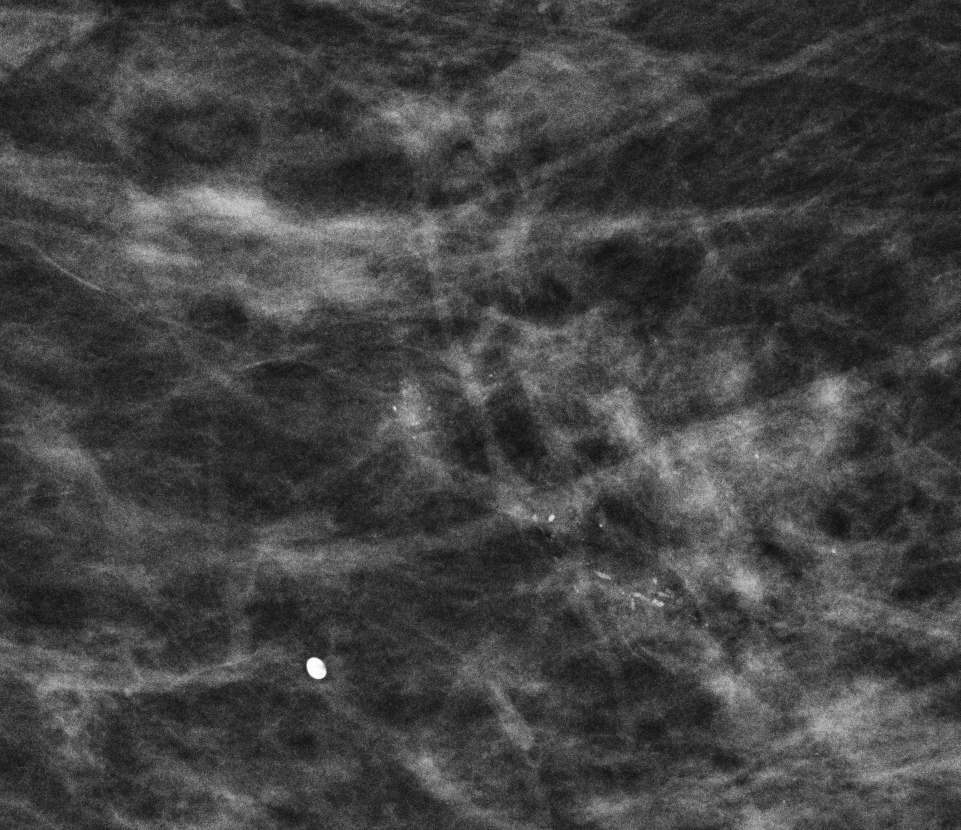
Cropped detail of a digital mammogram.
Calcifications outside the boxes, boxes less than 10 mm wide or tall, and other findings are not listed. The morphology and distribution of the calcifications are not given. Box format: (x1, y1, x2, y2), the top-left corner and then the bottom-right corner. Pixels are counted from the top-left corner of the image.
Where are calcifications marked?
In the image, one box marks microcalcifications, at (458, 444, 764, 643).